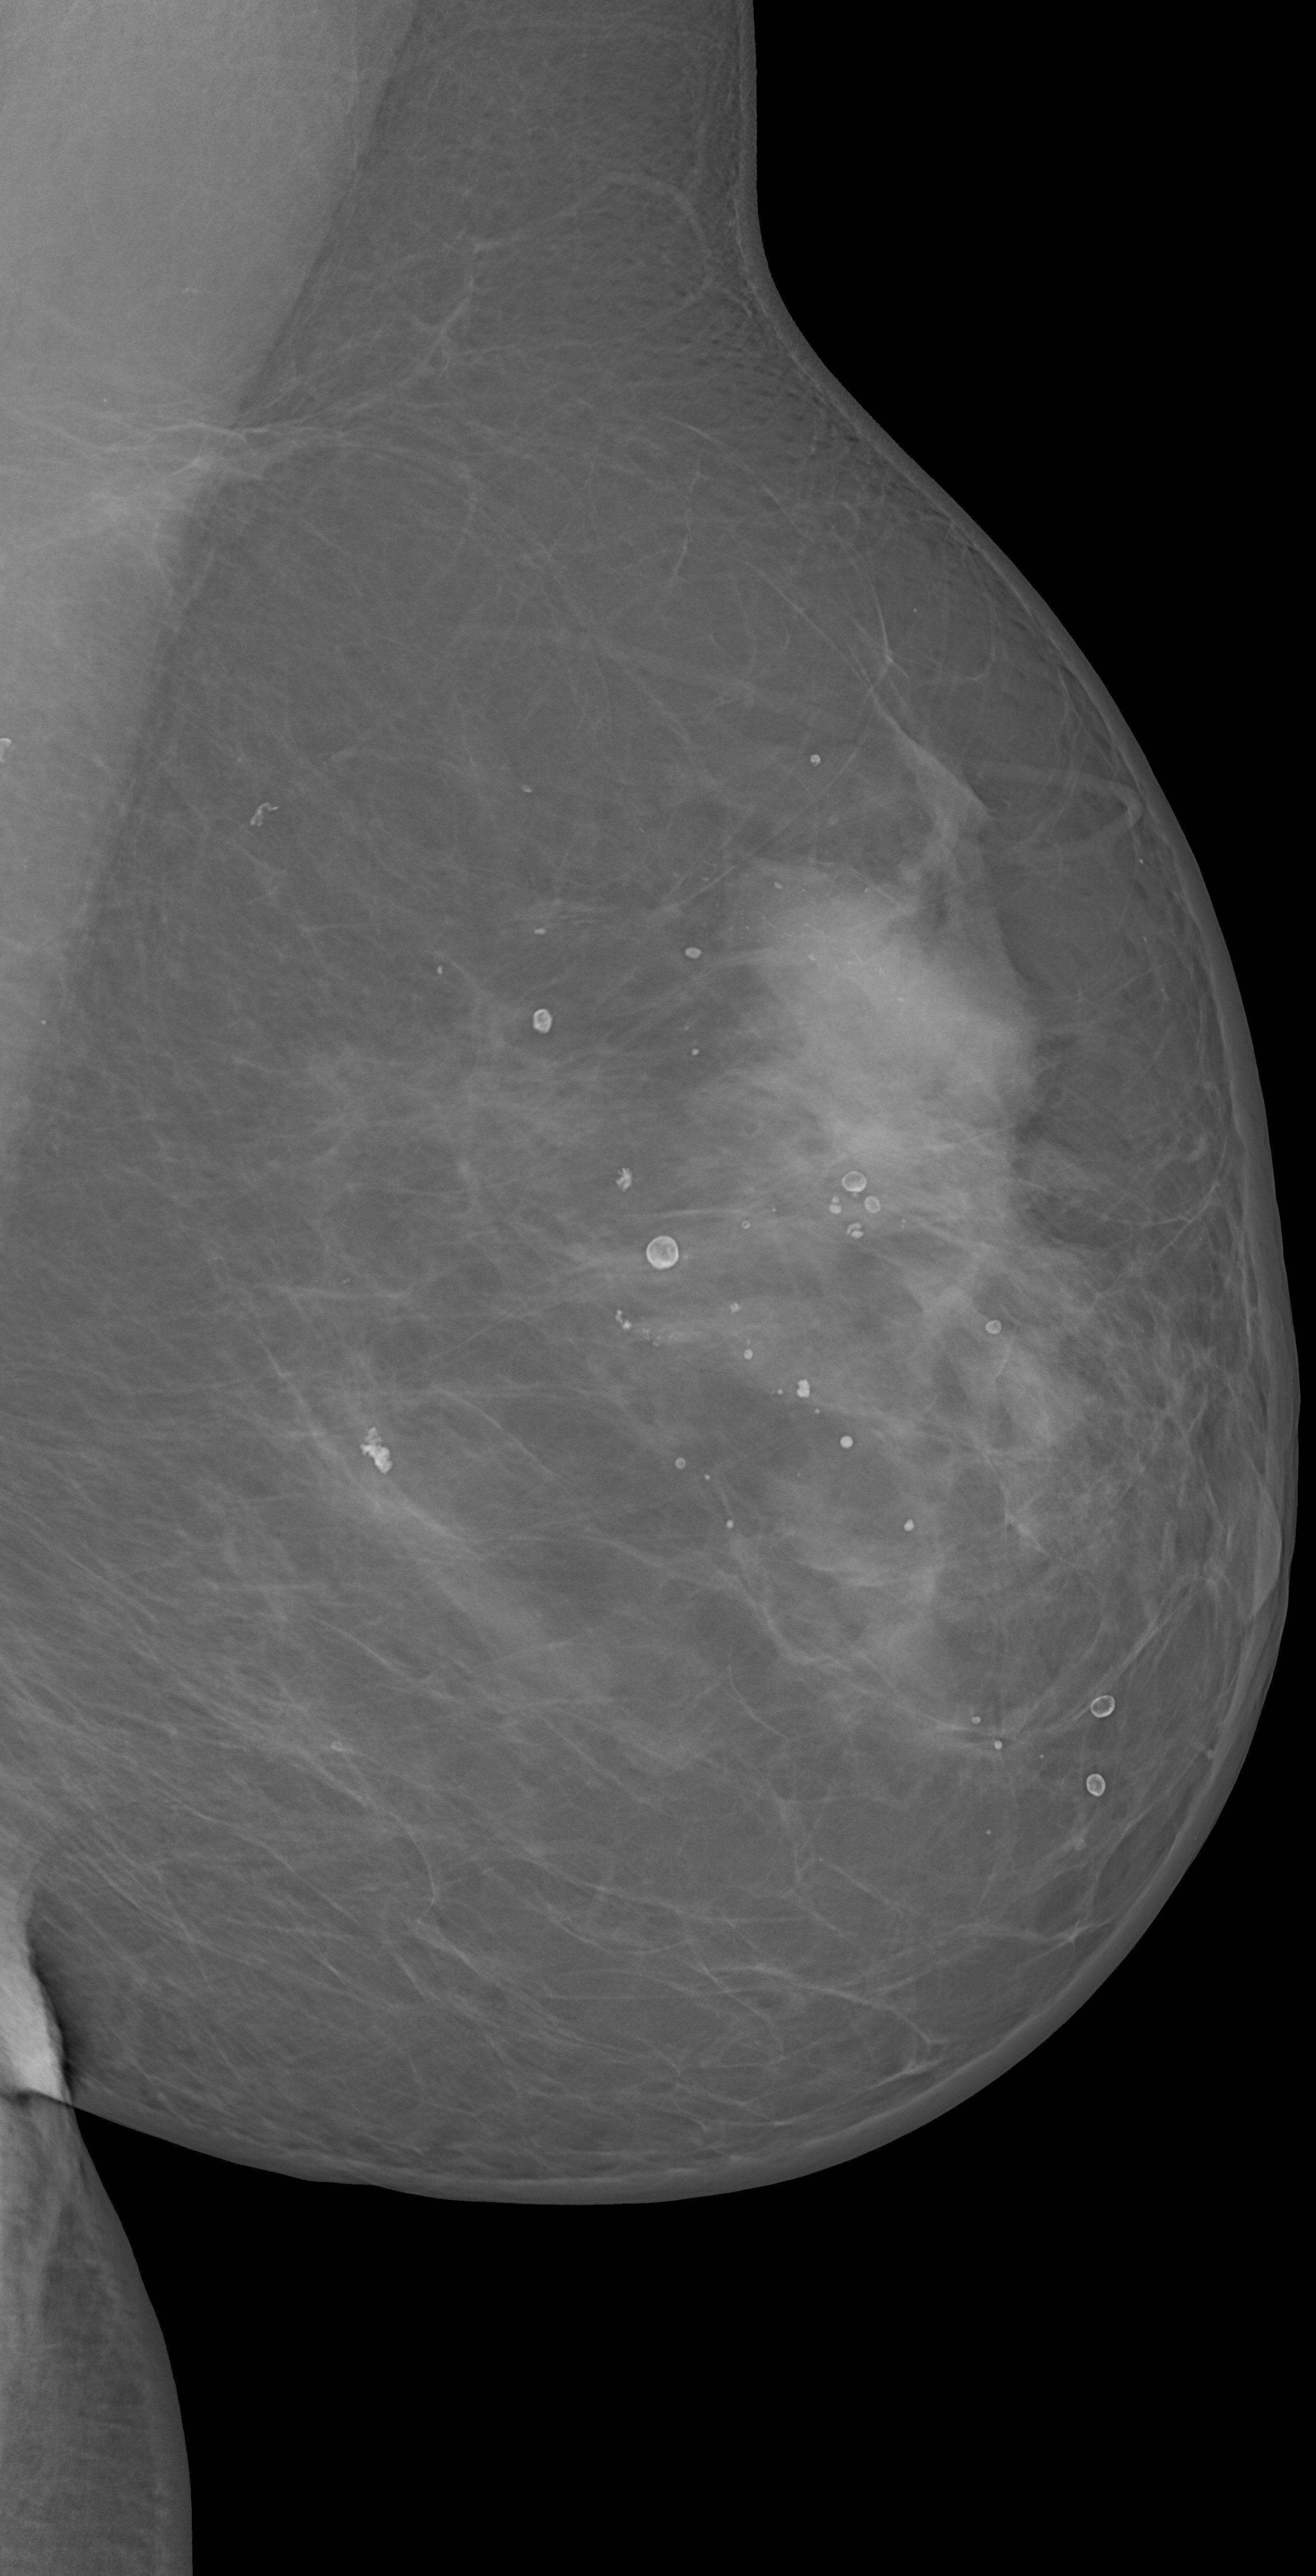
Left MLO mammogram.
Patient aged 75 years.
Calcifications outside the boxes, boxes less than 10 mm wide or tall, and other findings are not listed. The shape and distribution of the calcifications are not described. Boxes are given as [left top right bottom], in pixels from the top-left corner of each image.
The radiologists marked calcifications in image 1: [704 846 920 1012].
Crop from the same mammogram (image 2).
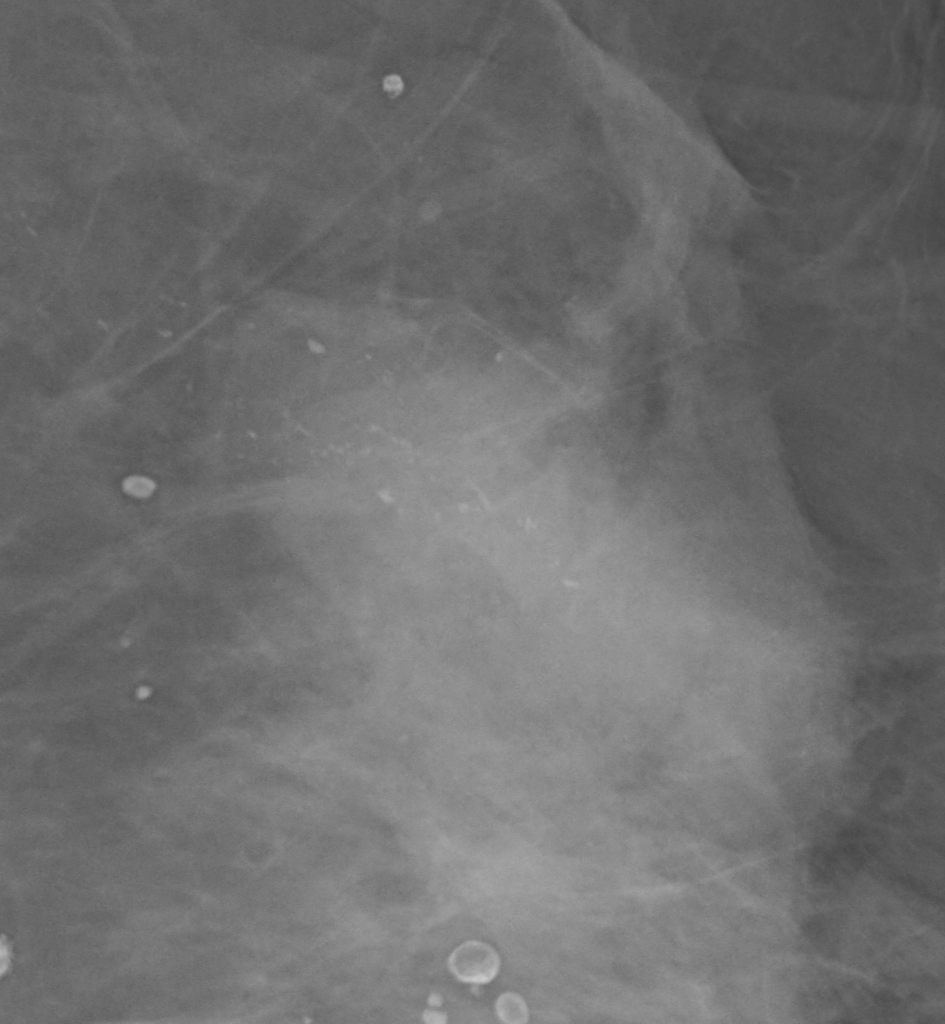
Calcifications are marked in image 2 (one box): [162 265 611 609].